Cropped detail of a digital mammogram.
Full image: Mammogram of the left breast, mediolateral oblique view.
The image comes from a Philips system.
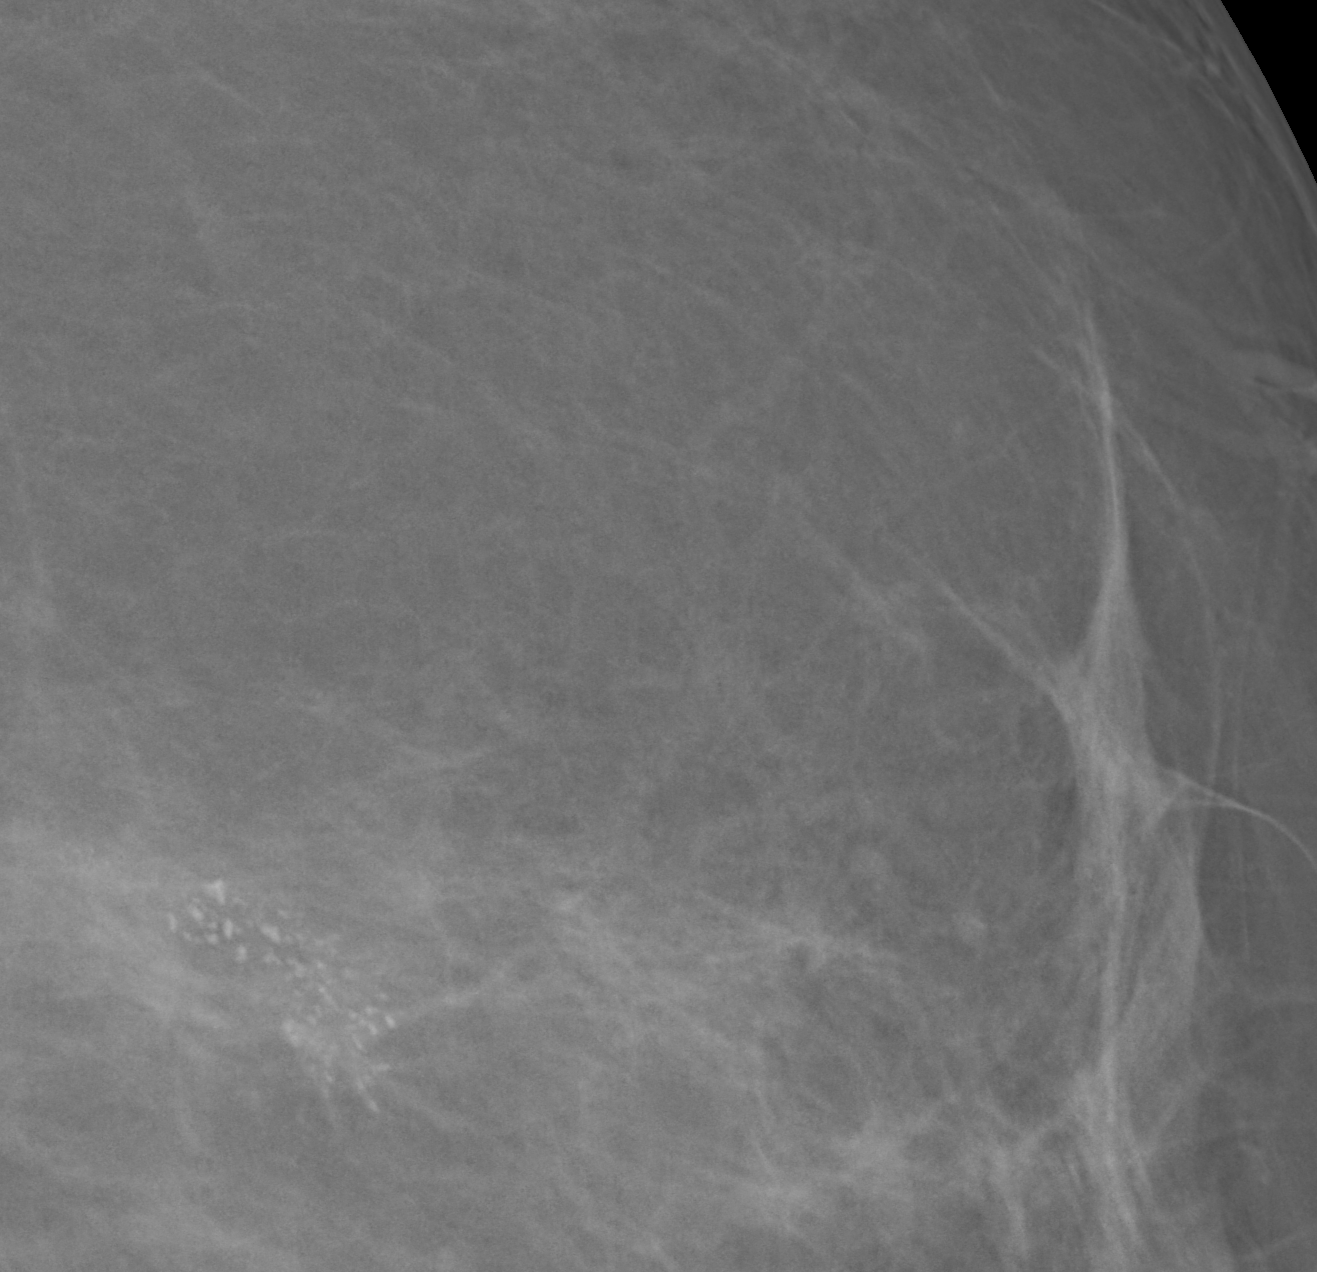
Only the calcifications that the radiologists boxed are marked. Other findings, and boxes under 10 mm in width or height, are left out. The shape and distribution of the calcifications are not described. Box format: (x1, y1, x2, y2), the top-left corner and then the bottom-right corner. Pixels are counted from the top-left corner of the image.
Marked: microcalcifications, at (71, 842, 412, 1132).